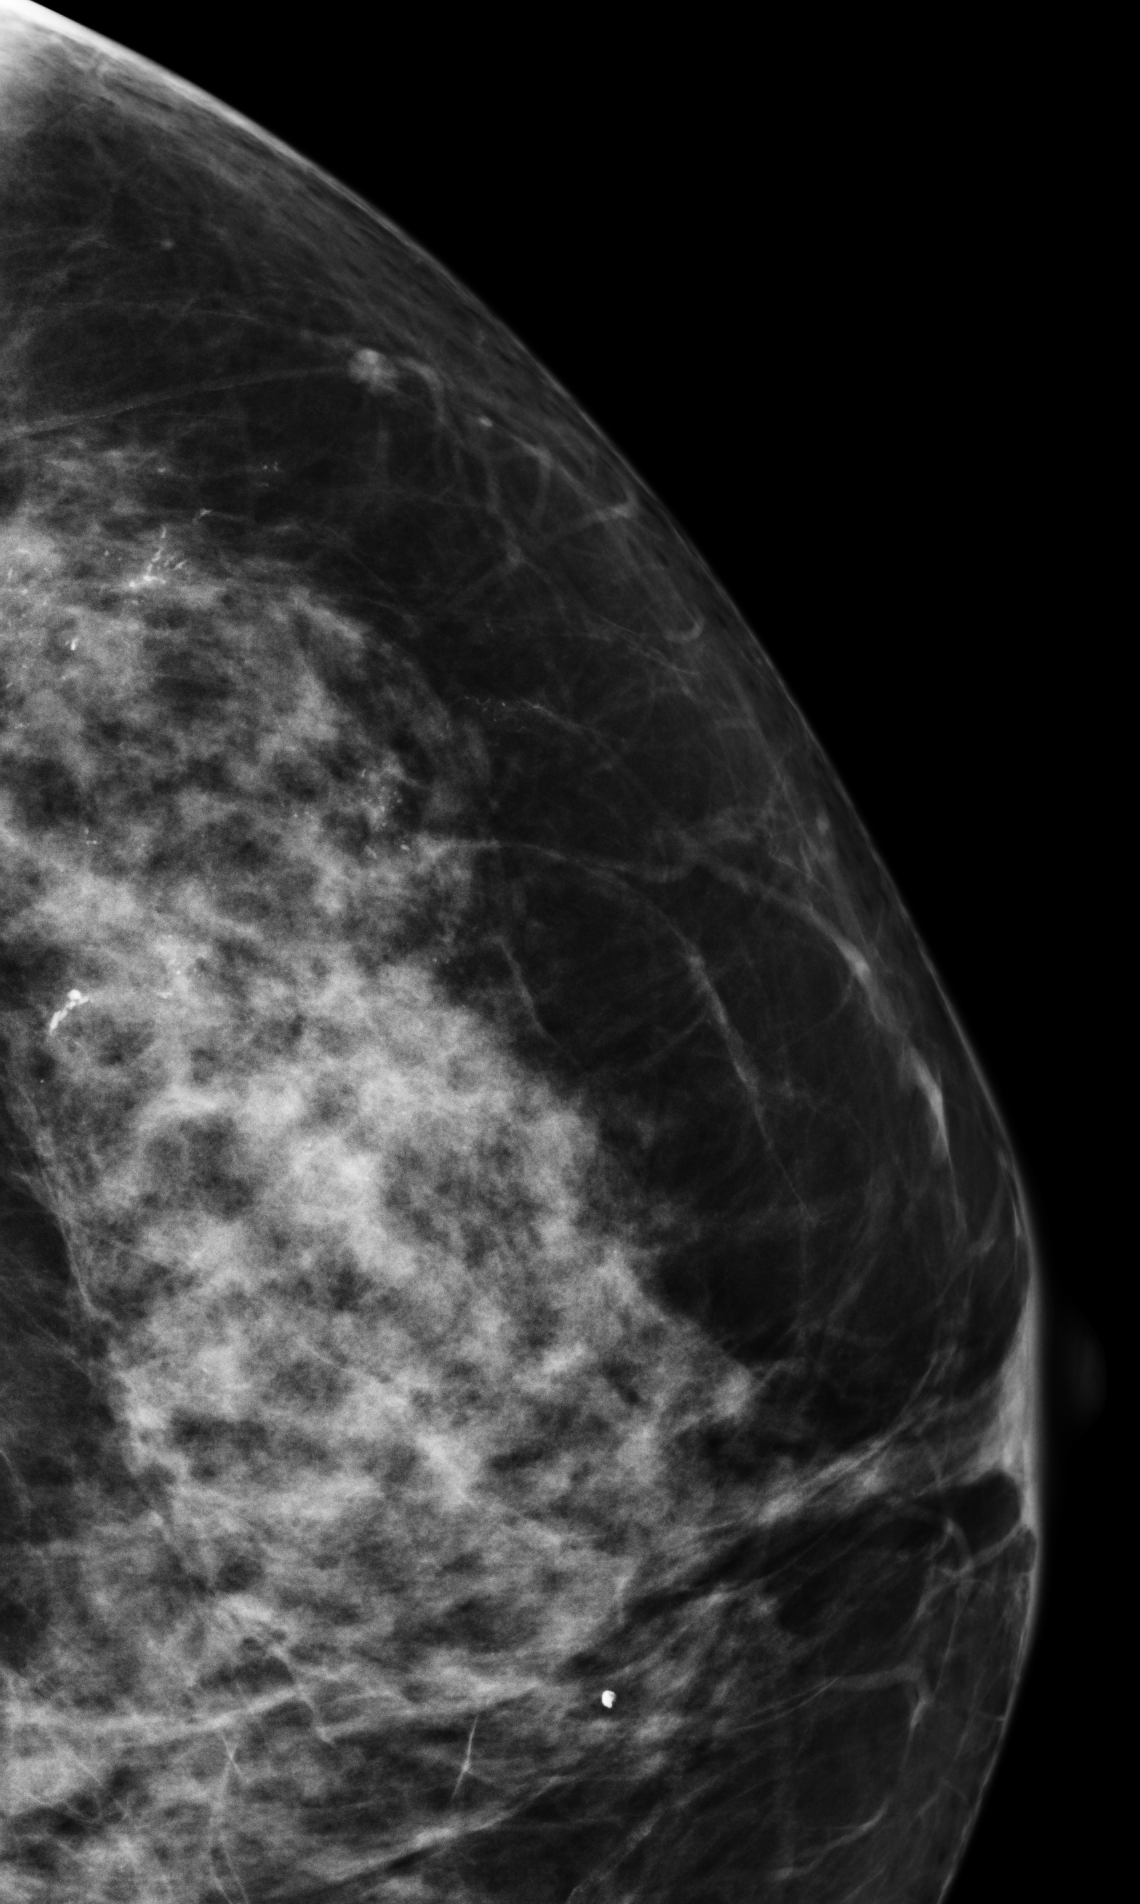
Close-up crop from a mammogram.
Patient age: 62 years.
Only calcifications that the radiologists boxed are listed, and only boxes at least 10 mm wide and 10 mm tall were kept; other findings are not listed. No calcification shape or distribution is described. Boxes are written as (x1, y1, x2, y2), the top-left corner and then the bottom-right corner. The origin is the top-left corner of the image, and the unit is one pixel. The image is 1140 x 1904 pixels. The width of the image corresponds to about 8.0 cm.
Marked microcalcifications: (0, 412, 619, 1069)
Box size (width x height): about 43 x 46 mm